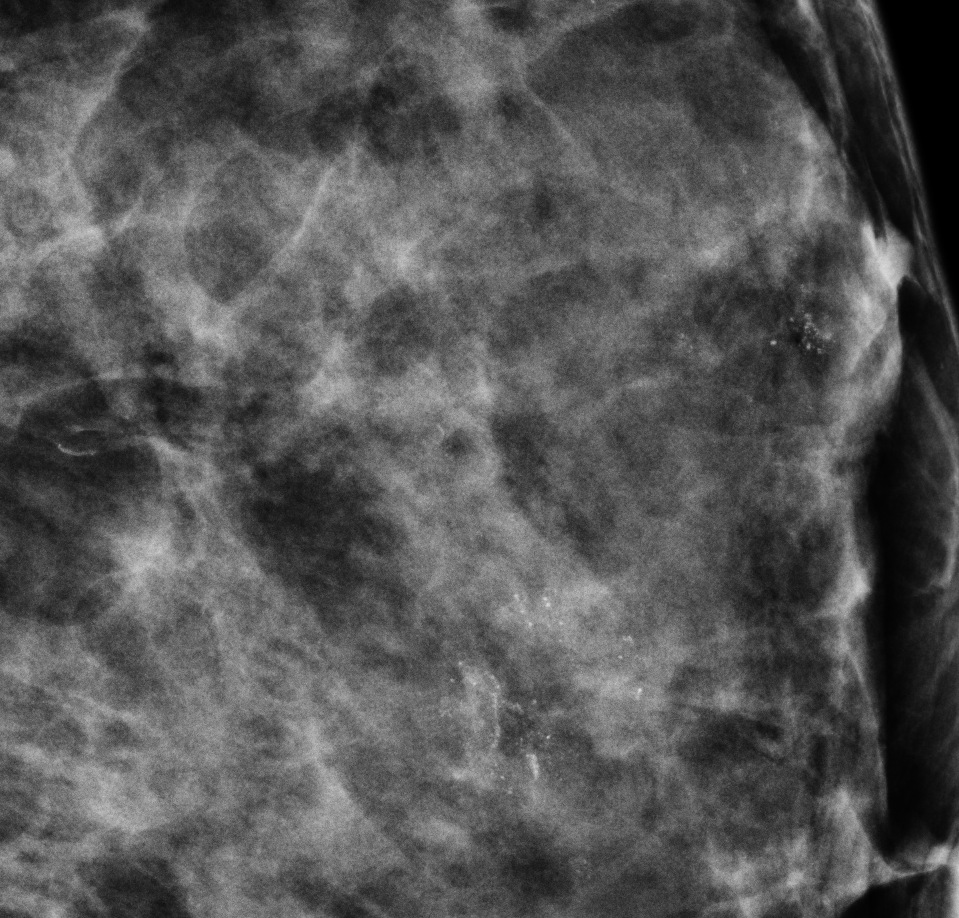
This image is cropped from a mammogram.
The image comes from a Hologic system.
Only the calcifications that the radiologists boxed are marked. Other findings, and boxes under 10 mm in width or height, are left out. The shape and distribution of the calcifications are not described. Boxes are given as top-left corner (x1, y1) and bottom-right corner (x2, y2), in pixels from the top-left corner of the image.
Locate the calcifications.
Marked: microcalcifications, at {"x1": 462, "y1": 567, "x2": 677, "y2": 824}.